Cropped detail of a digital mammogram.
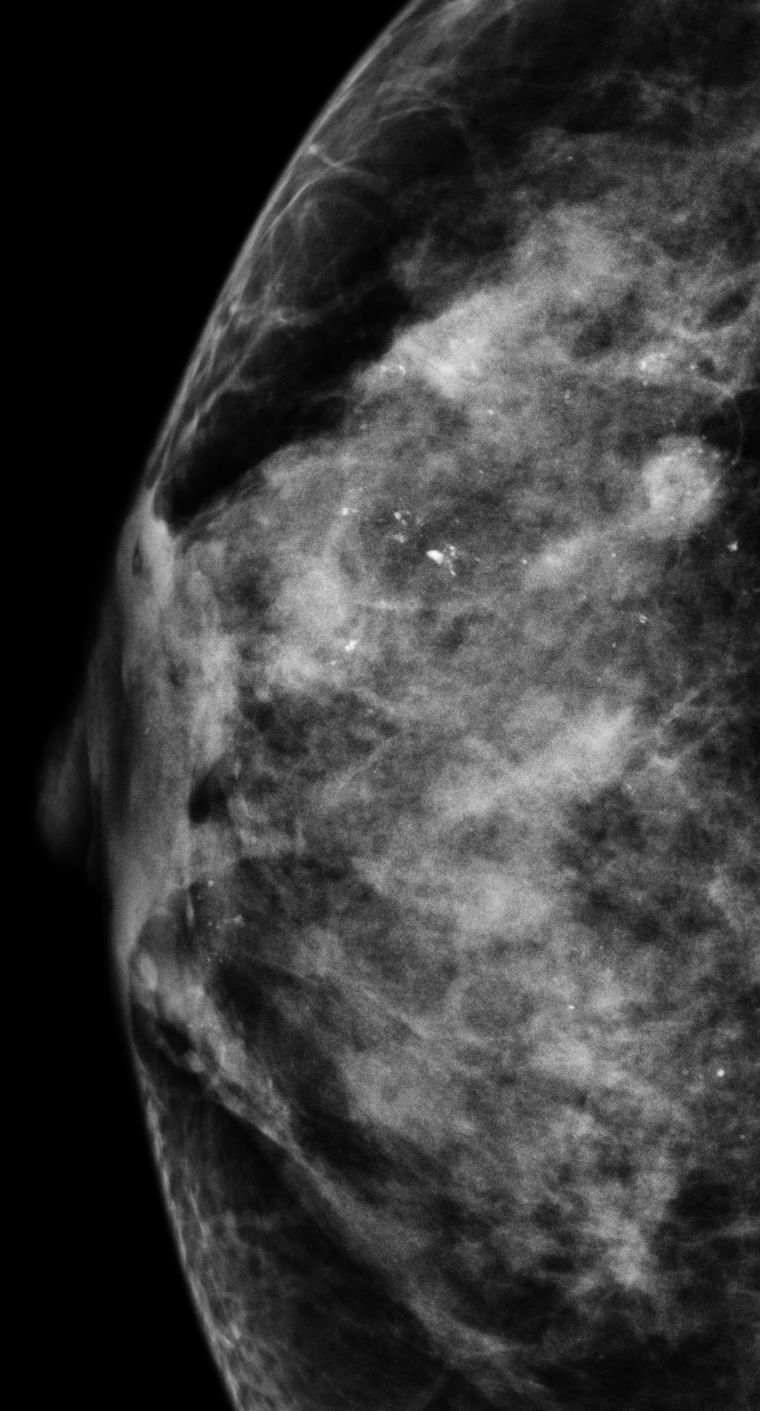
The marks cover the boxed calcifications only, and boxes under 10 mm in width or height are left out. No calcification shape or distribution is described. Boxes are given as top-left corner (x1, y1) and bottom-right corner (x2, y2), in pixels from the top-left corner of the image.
Marked: calcifications, at {"x1": 296, "y1": 286, "x2": 757, "y2": 618}.